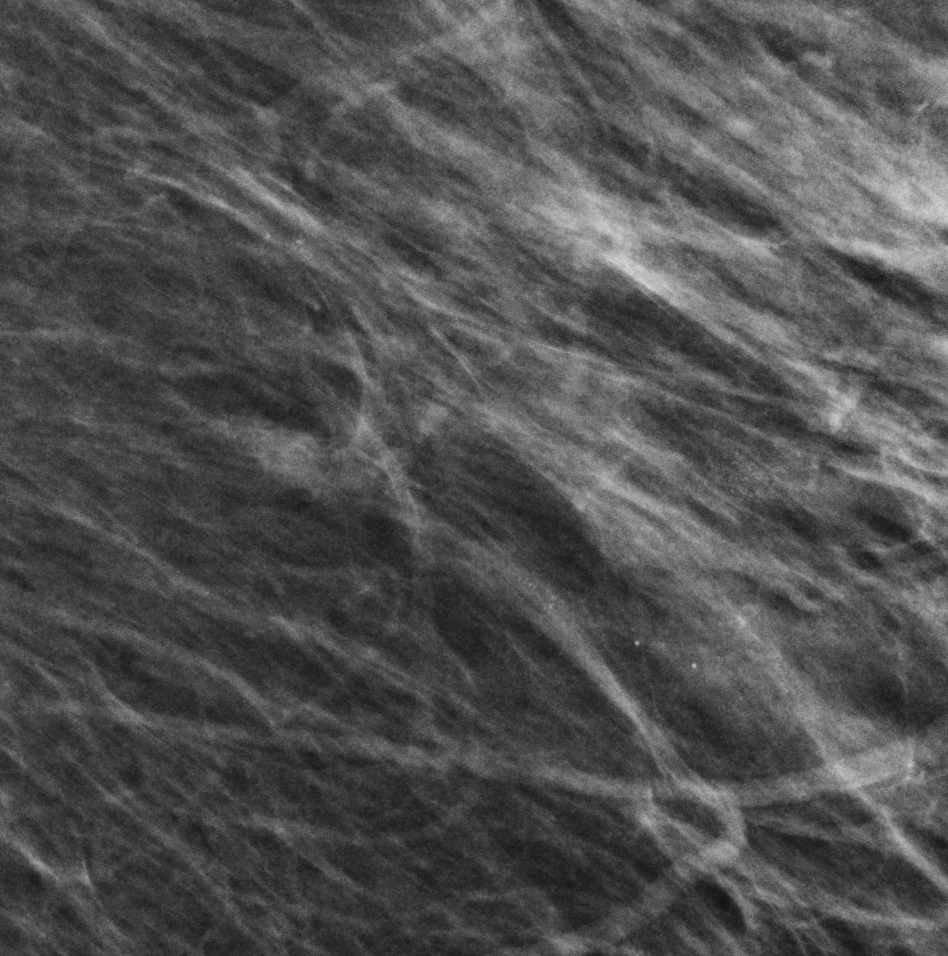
Close-up crop from a mammogram.
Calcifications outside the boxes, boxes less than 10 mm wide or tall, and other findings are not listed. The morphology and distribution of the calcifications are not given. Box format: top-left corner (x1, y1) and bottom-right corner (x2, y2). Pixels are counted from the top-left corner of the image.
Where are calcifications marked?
Marked: microcalcifications, at {"x1": 479, "y1": 541, "x2": 753, "y2": 722}.